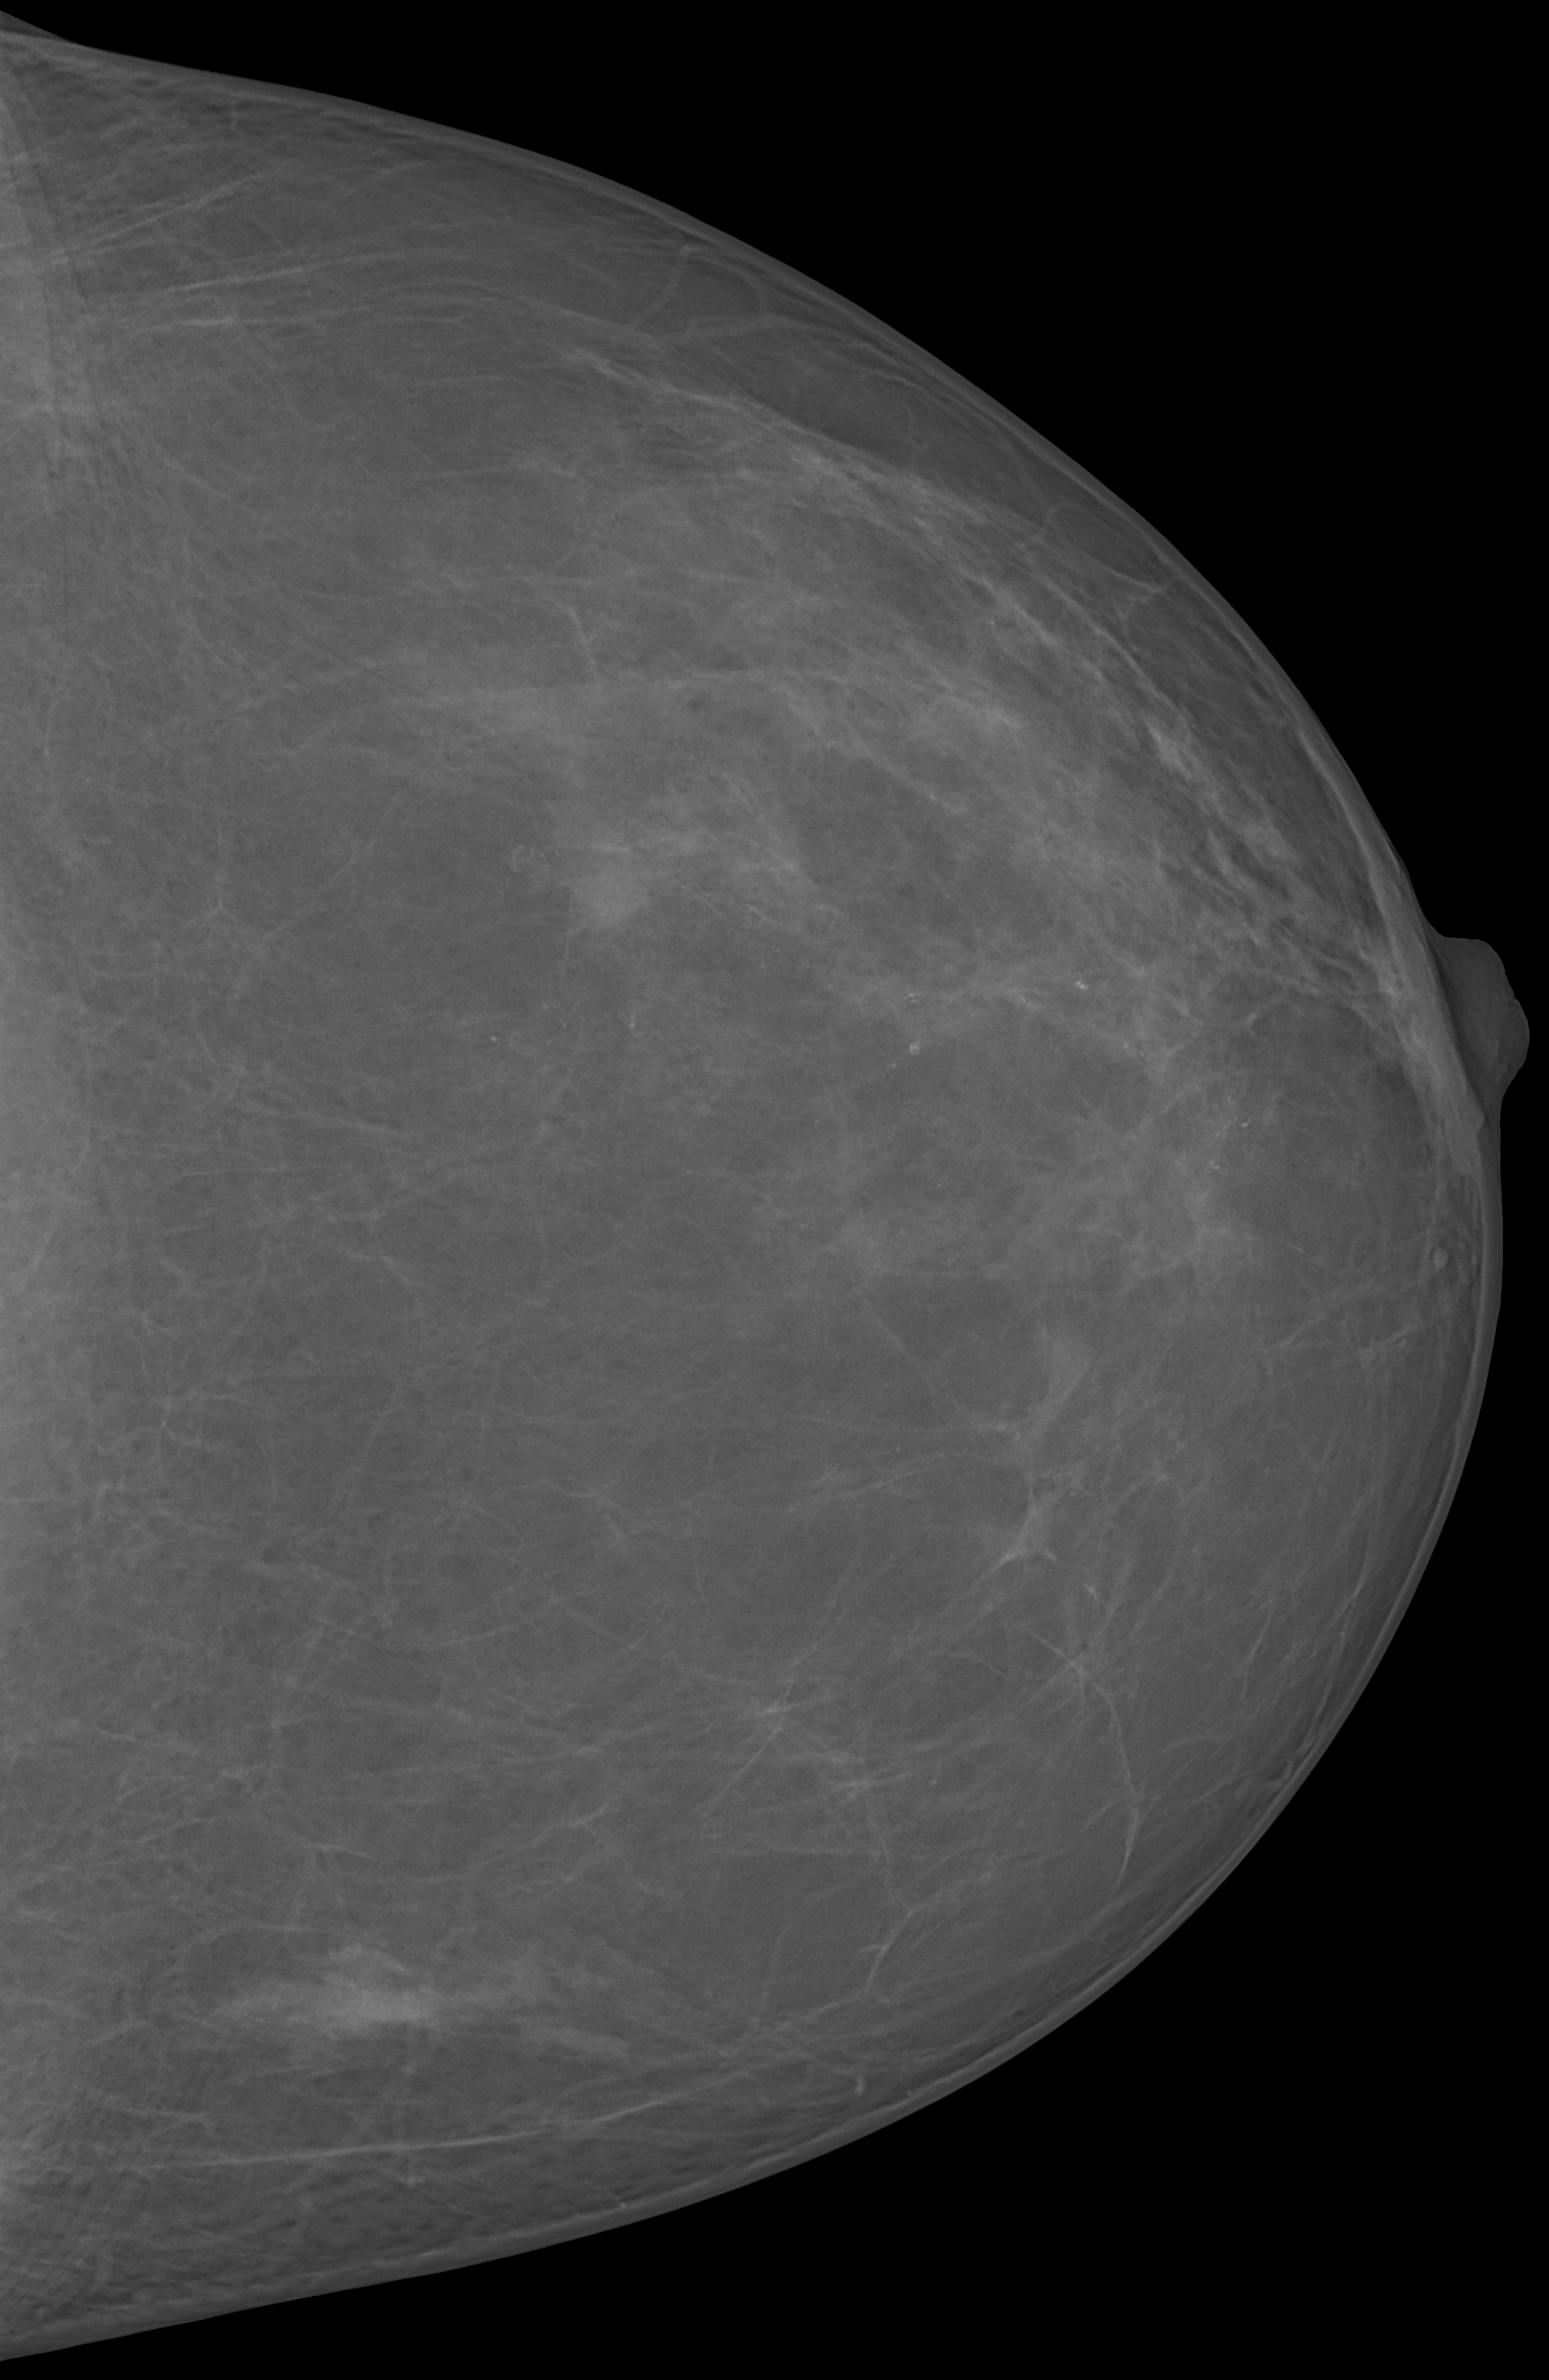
Left craniocaudal (CC) mammogram.
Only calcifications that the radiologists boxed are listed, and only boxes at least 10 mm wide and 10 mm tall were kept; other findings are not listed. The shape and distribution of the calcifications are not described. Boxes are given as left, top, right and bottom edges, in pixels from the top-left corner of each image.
Marked in image 1: microcalcifications, at (left=477, top=966, right=1263, bottom=1165).
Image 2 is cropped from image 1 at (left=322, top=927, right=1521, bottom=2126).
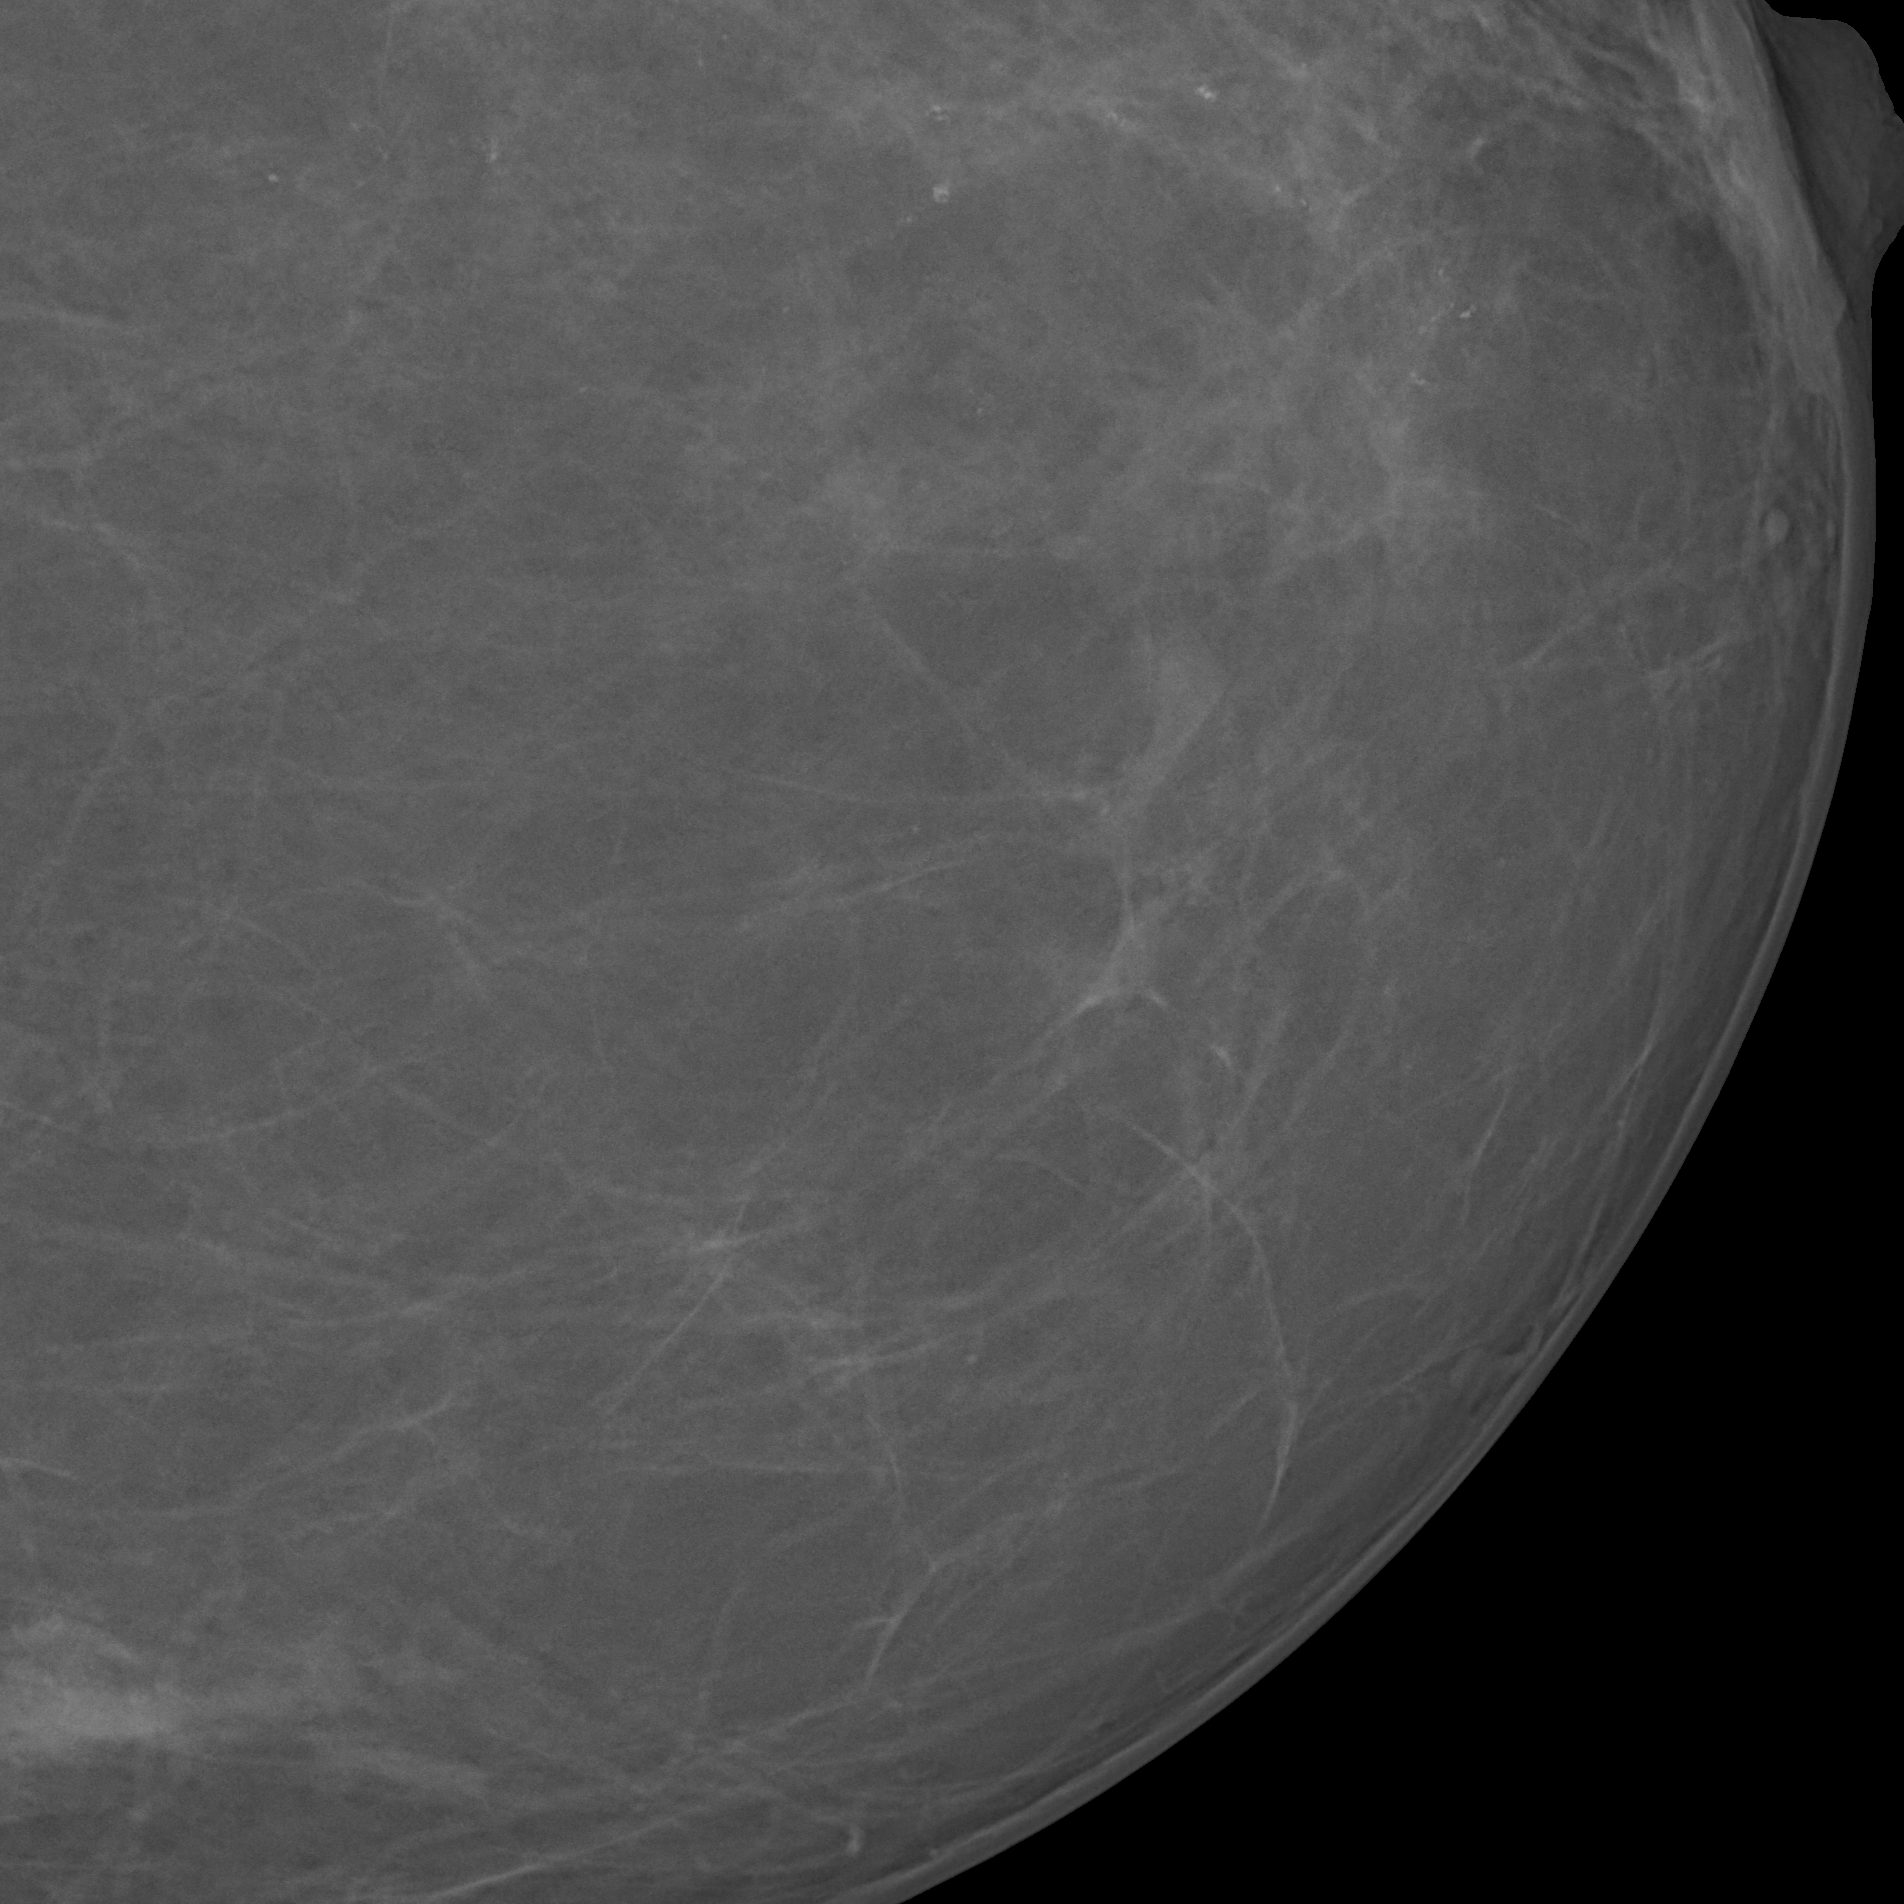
Microcalcifications are marked in image 2 (one box): (left=247, top=63, right=1495, bottom=378).